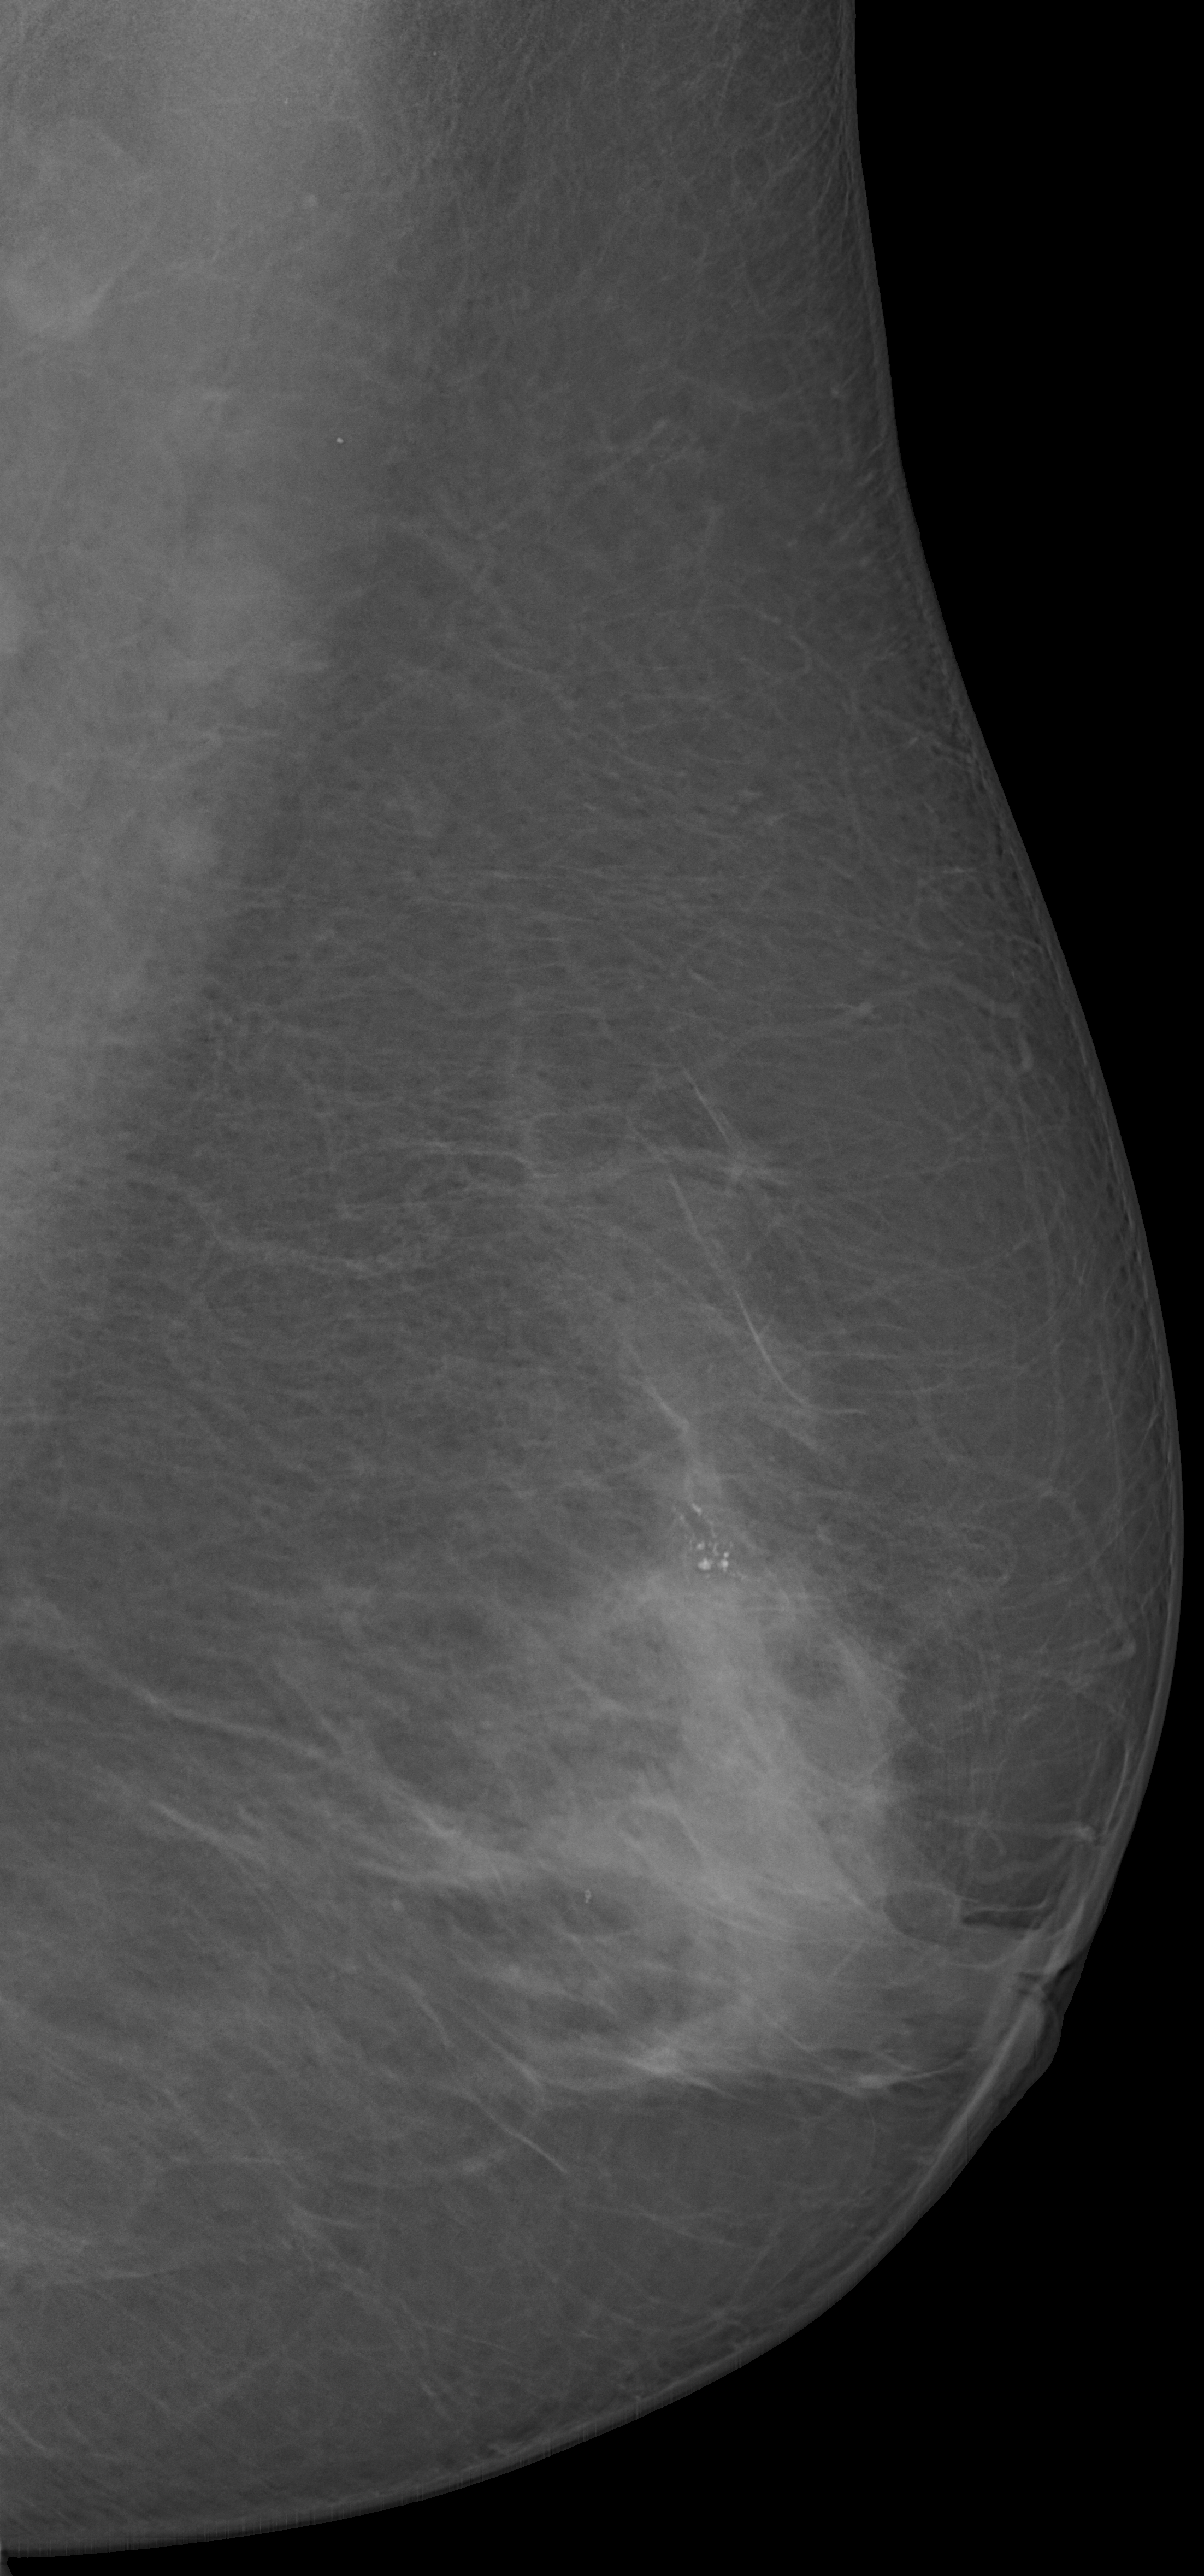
Digital mammography, left breast, mediolateral oblique projection.
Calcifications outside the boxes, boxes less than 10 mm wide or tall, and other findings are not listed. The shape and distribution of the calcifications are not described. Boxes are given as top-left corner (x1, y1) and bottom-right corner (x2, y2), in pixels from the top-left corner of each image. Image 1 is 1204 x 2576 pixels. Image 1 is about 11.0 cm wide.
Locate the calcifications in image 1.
Marked in image 1: microcalcifications, at (x1=654, y1=1492, x2=764, y2=1604).
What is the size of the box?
Size of the box: about 10 x 10 mm (width x height).
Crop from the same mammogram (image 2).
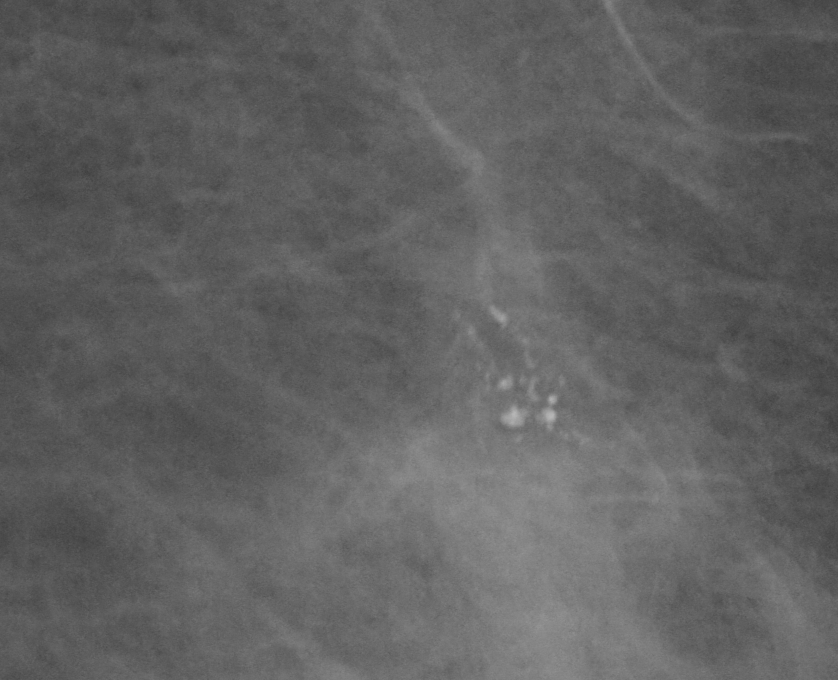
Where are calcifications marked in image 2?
In image 2, the box around the marked calcifications lies at (x1=421, y1=285, x2=622, y2=489).